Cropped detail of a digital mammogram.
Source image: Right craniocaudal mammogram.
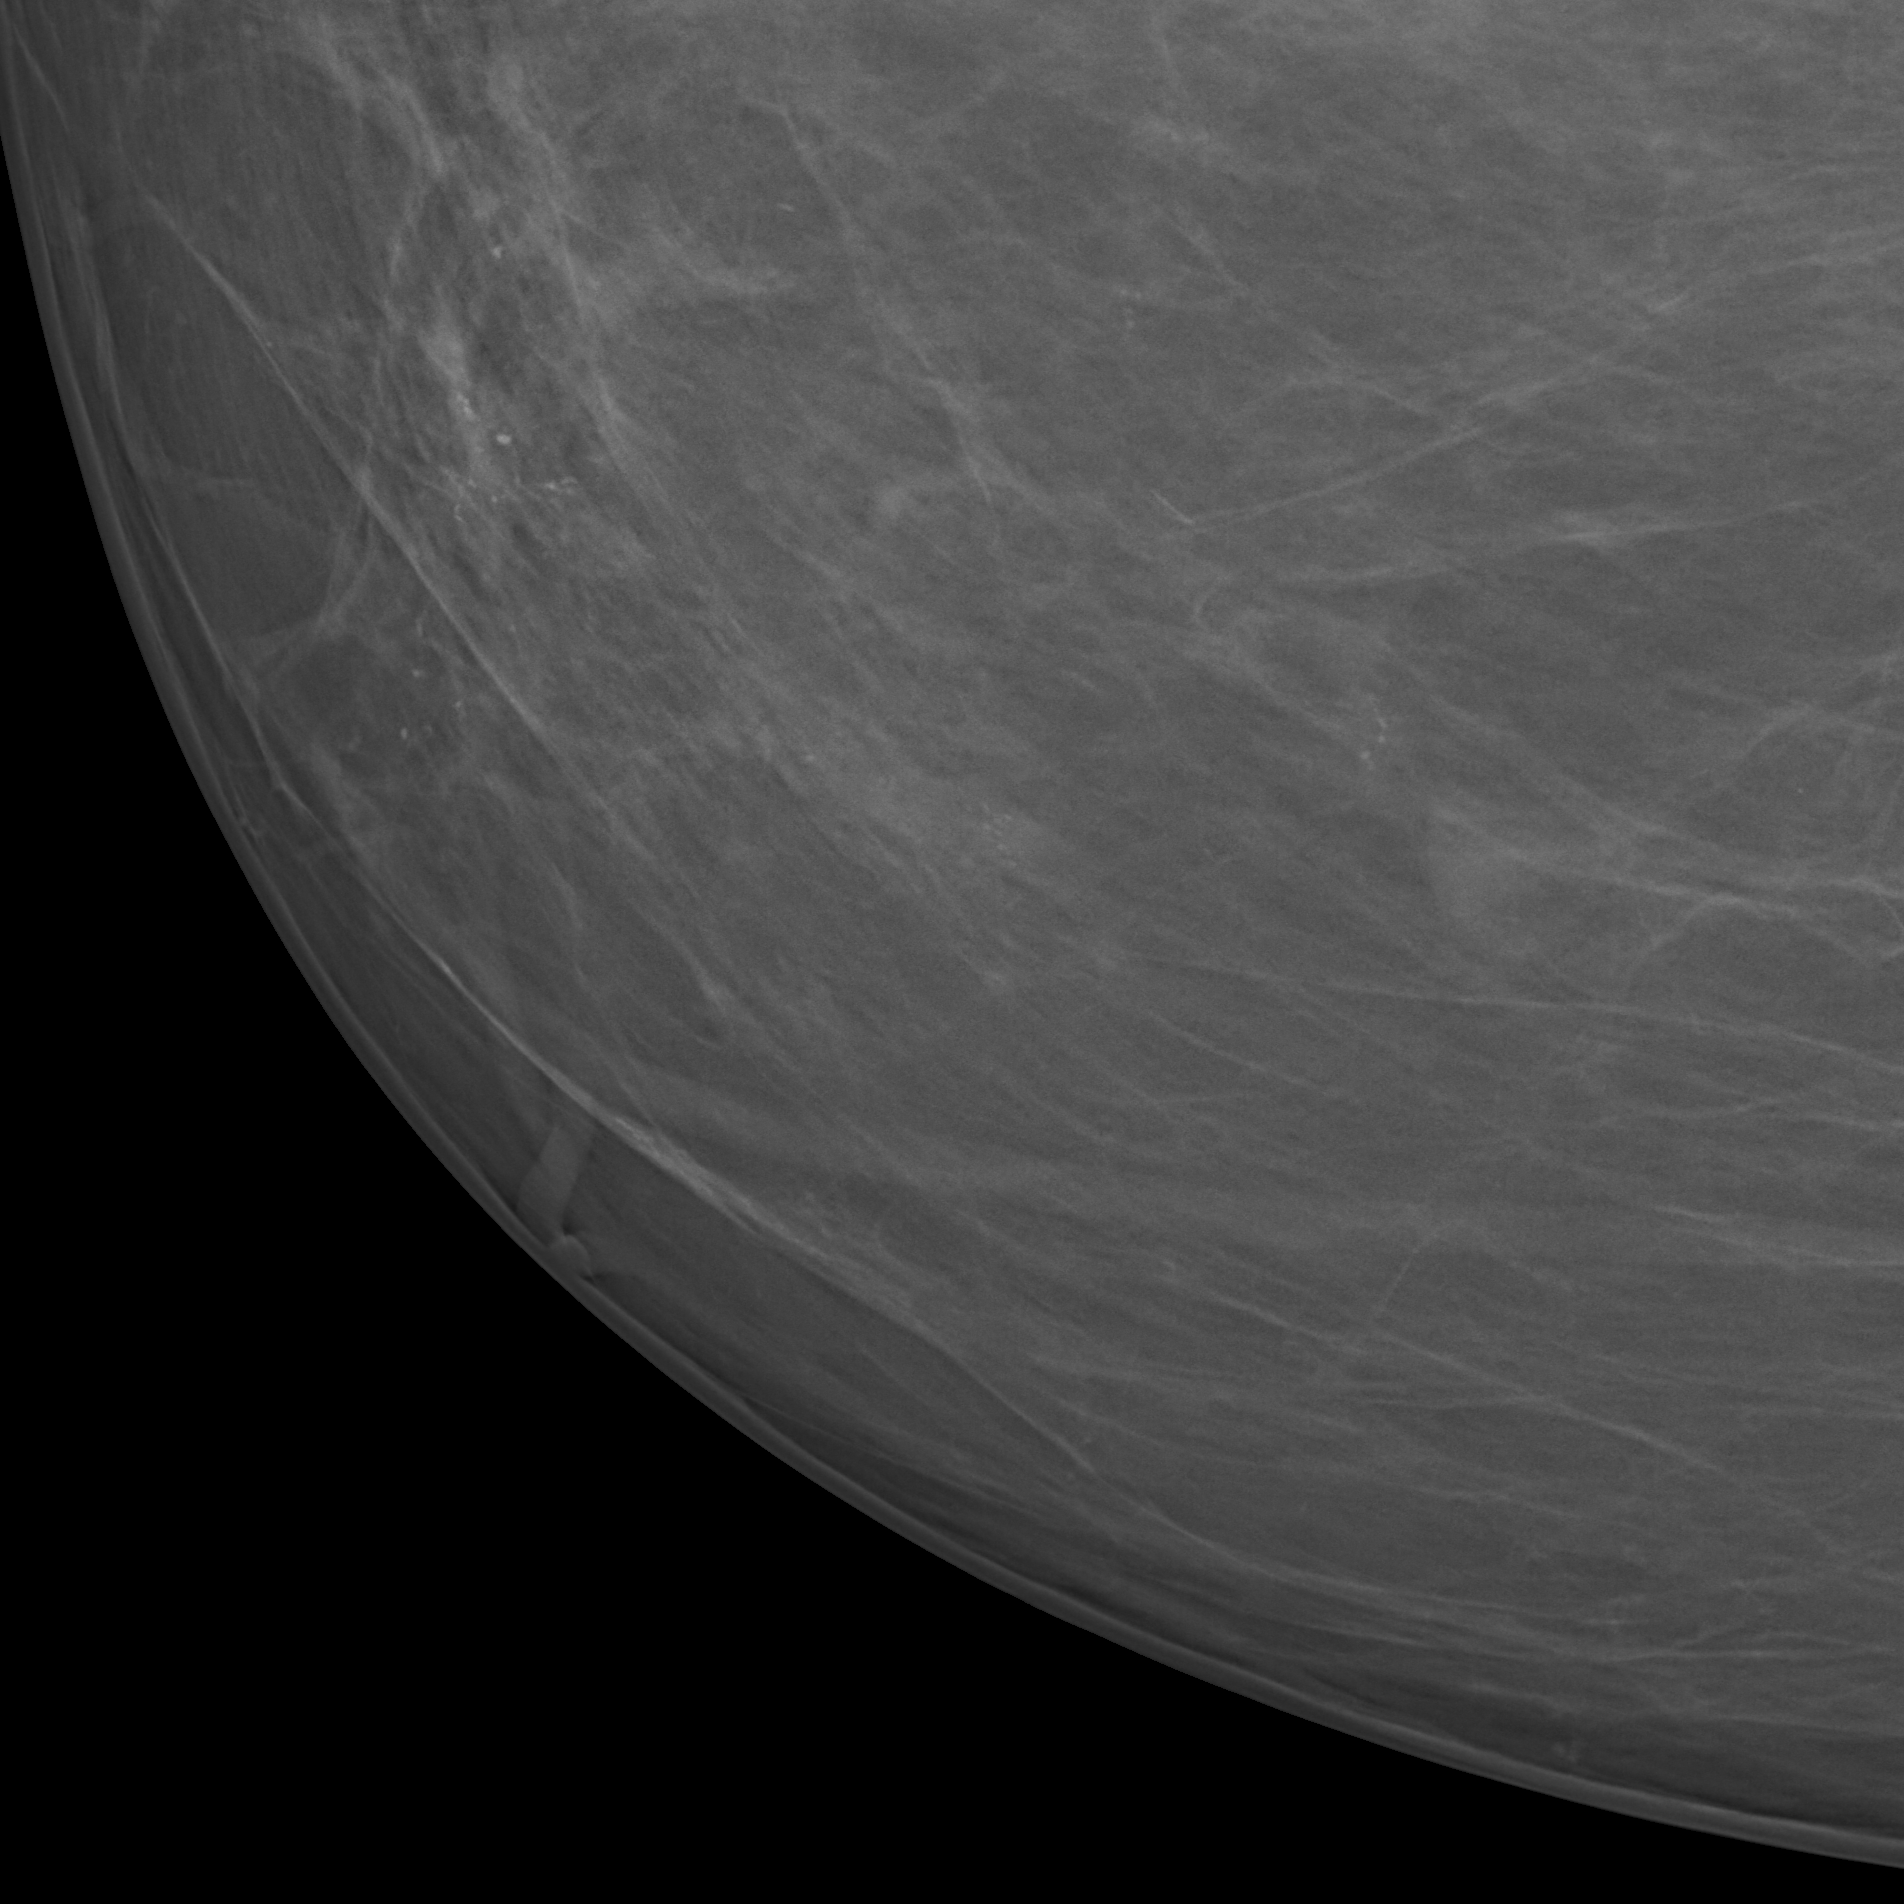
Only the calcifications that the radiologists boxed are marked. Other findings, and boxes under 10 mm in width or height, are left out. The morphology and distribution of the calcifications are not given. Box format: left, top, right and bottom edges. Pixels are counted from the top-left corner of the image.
In the image, one box marks calcifications, at {"left": 279, "top": 143, "right": 1412, "bottom": 844}.